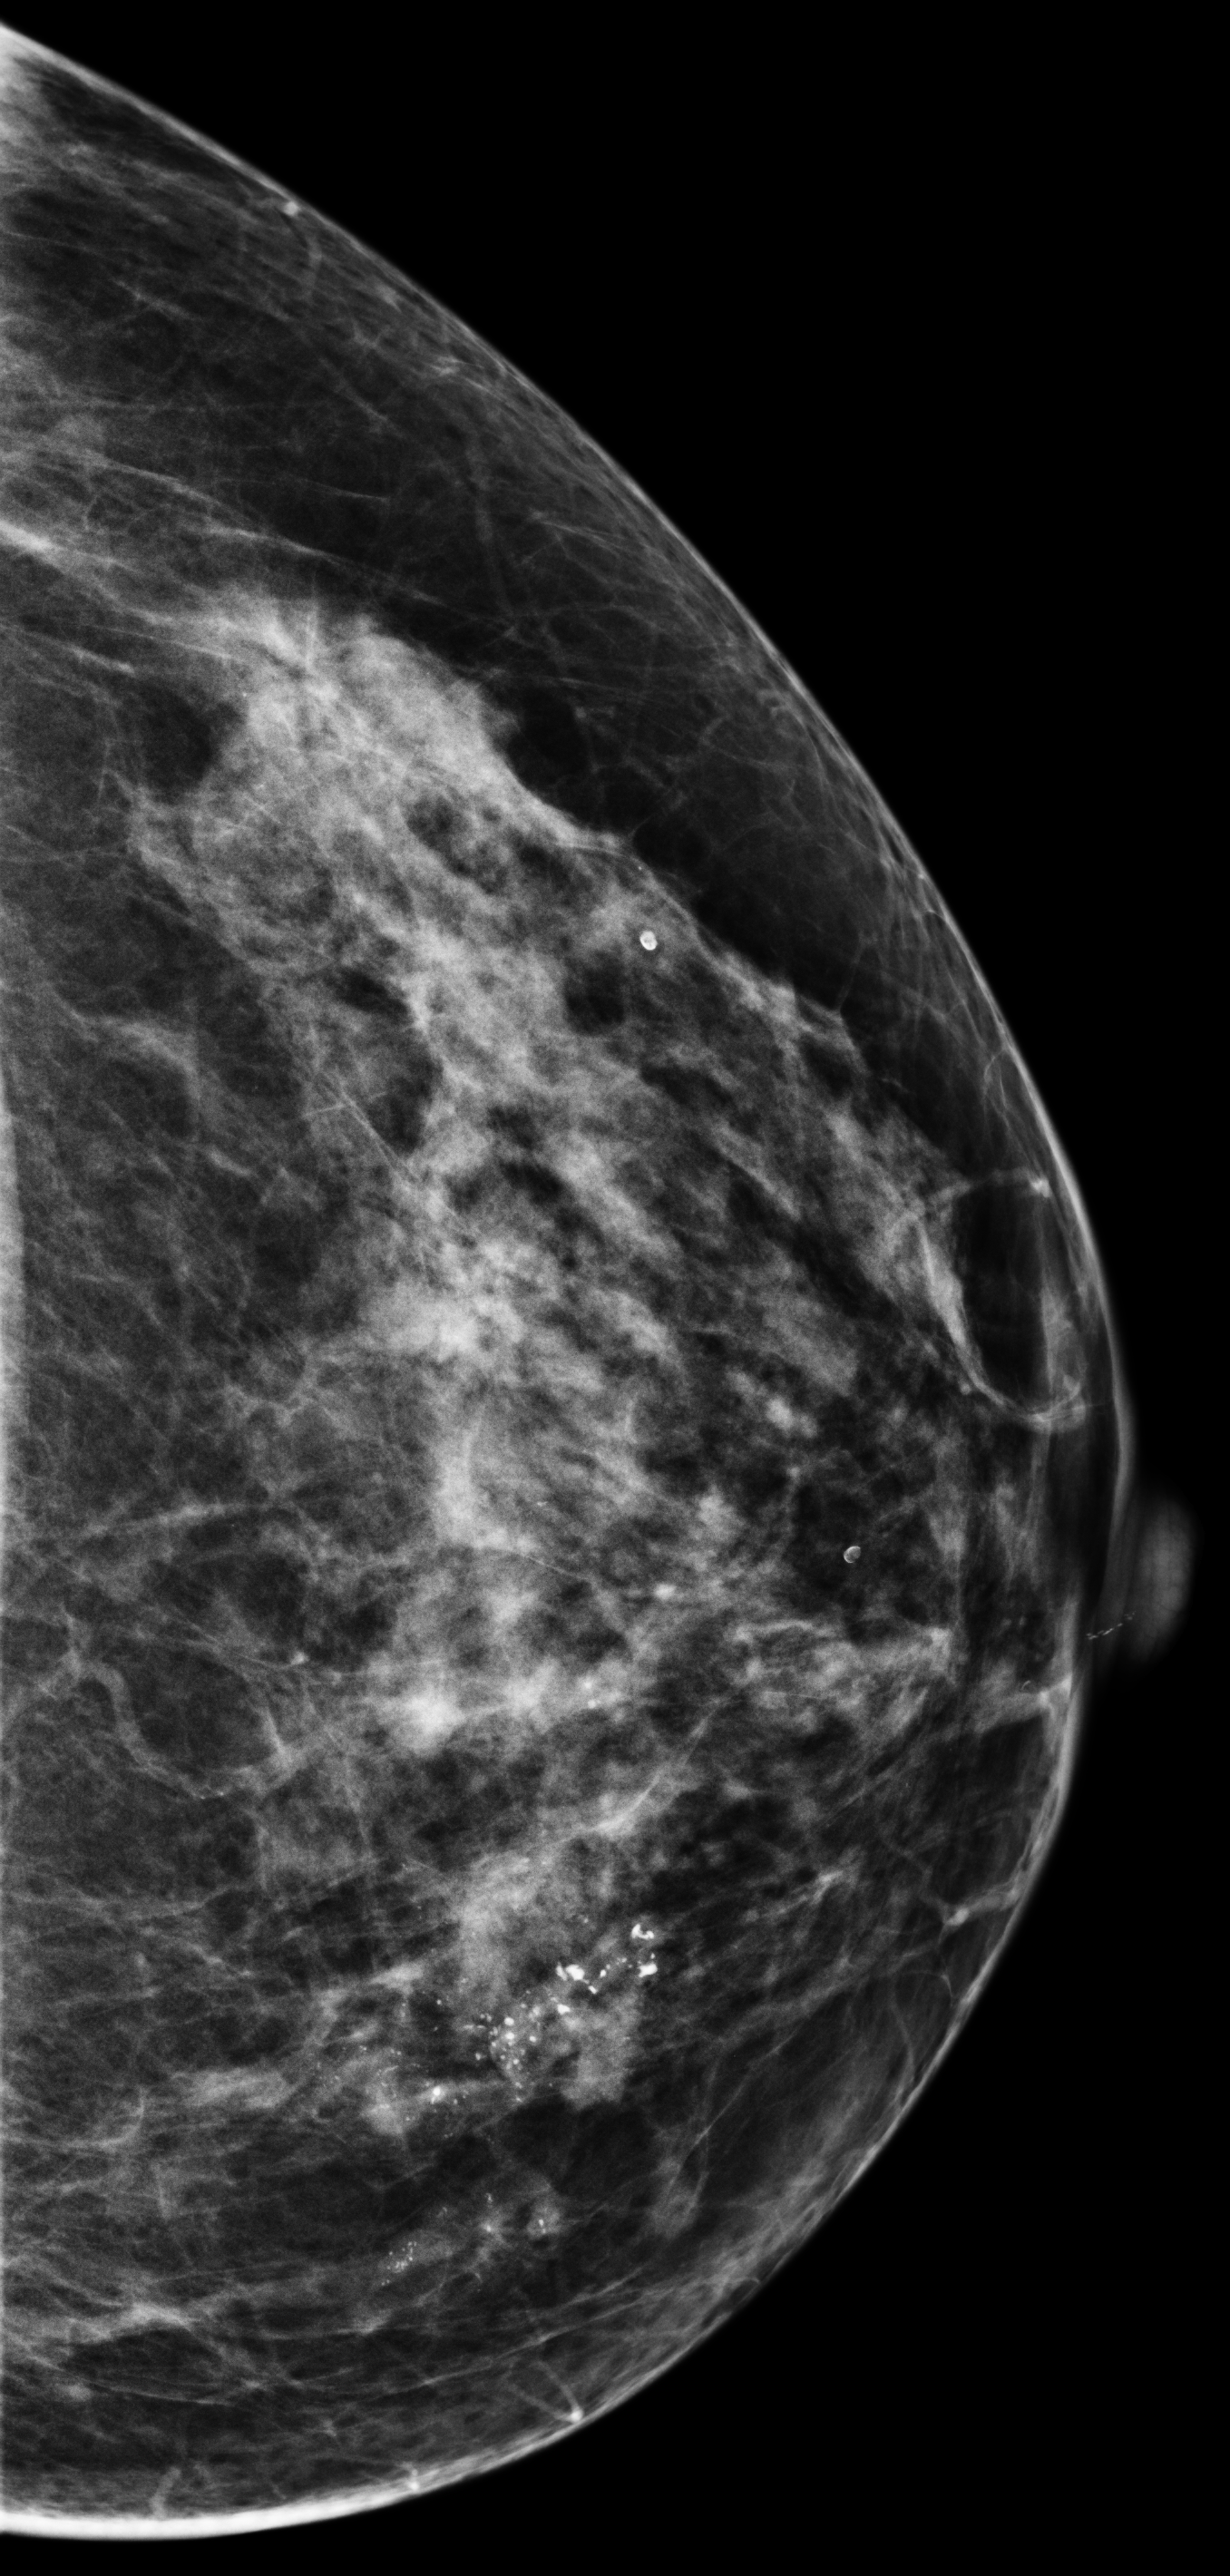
This is the craniocaudal view of the left breast.
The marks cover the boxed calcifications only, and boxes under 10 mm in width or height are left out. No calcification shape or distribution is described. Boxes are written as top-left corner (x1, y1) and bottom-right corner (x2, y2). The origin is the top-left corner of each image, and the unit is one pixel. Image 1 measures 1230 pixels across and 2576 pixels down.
Microcalcifications are marked in image 1 (one box): {"x1": 264, "y1": 1913, "x2": 668, "y2": 2285}.
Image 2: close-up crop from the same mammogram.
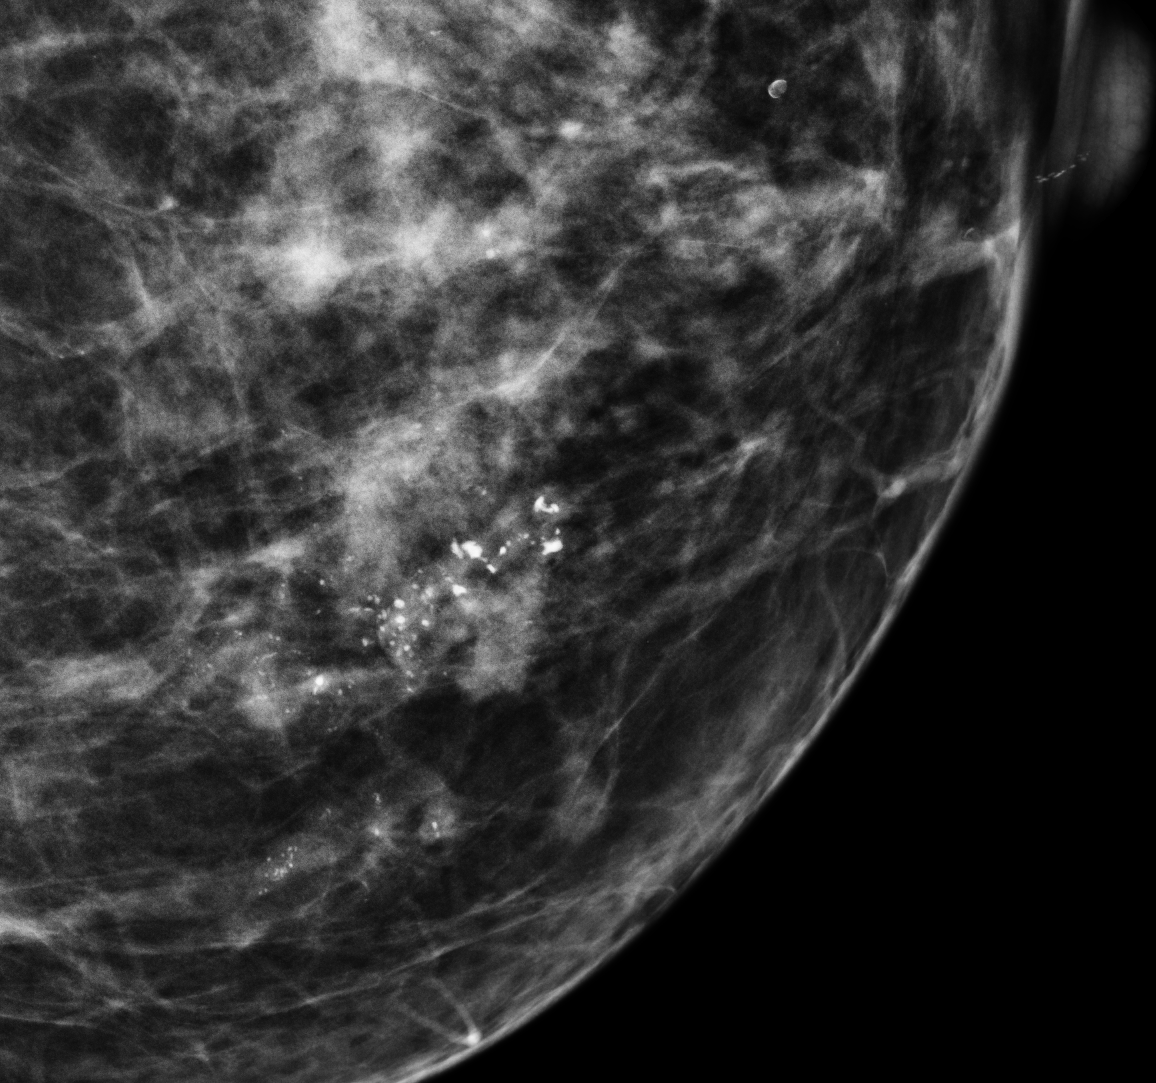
Marked in image 2: microcalcifications, at {"x1": 129, "y1": 484, "x2": 574, "y2": 894}.